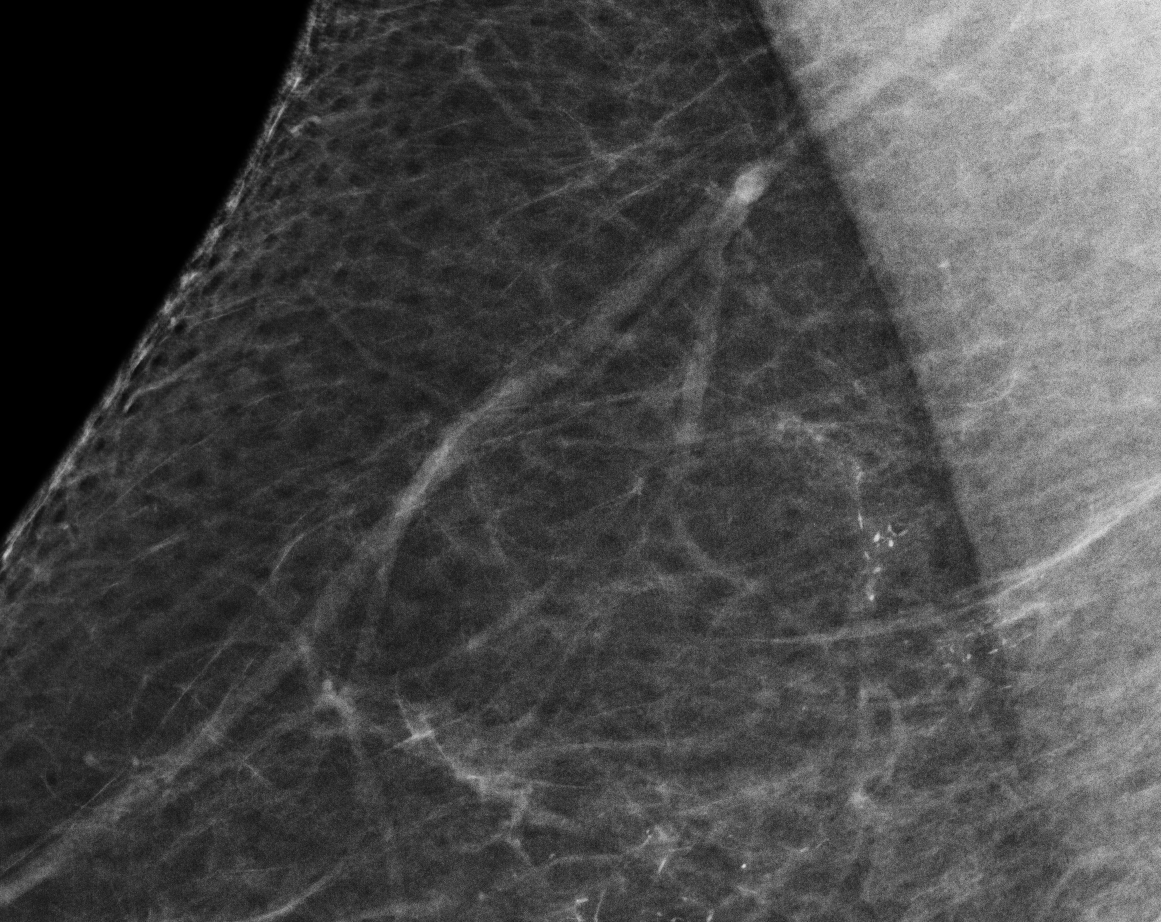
Close-up crop from a mammogram.
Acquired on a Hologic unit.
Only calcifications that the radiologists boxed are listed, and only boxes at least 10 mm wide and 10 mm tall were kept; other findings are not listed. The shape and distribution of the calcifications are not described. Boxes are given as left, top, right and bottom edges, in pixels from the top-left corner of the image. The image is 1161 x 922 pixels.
Marked calcifications: (left=817, top=450, right=1042, bottom=718)